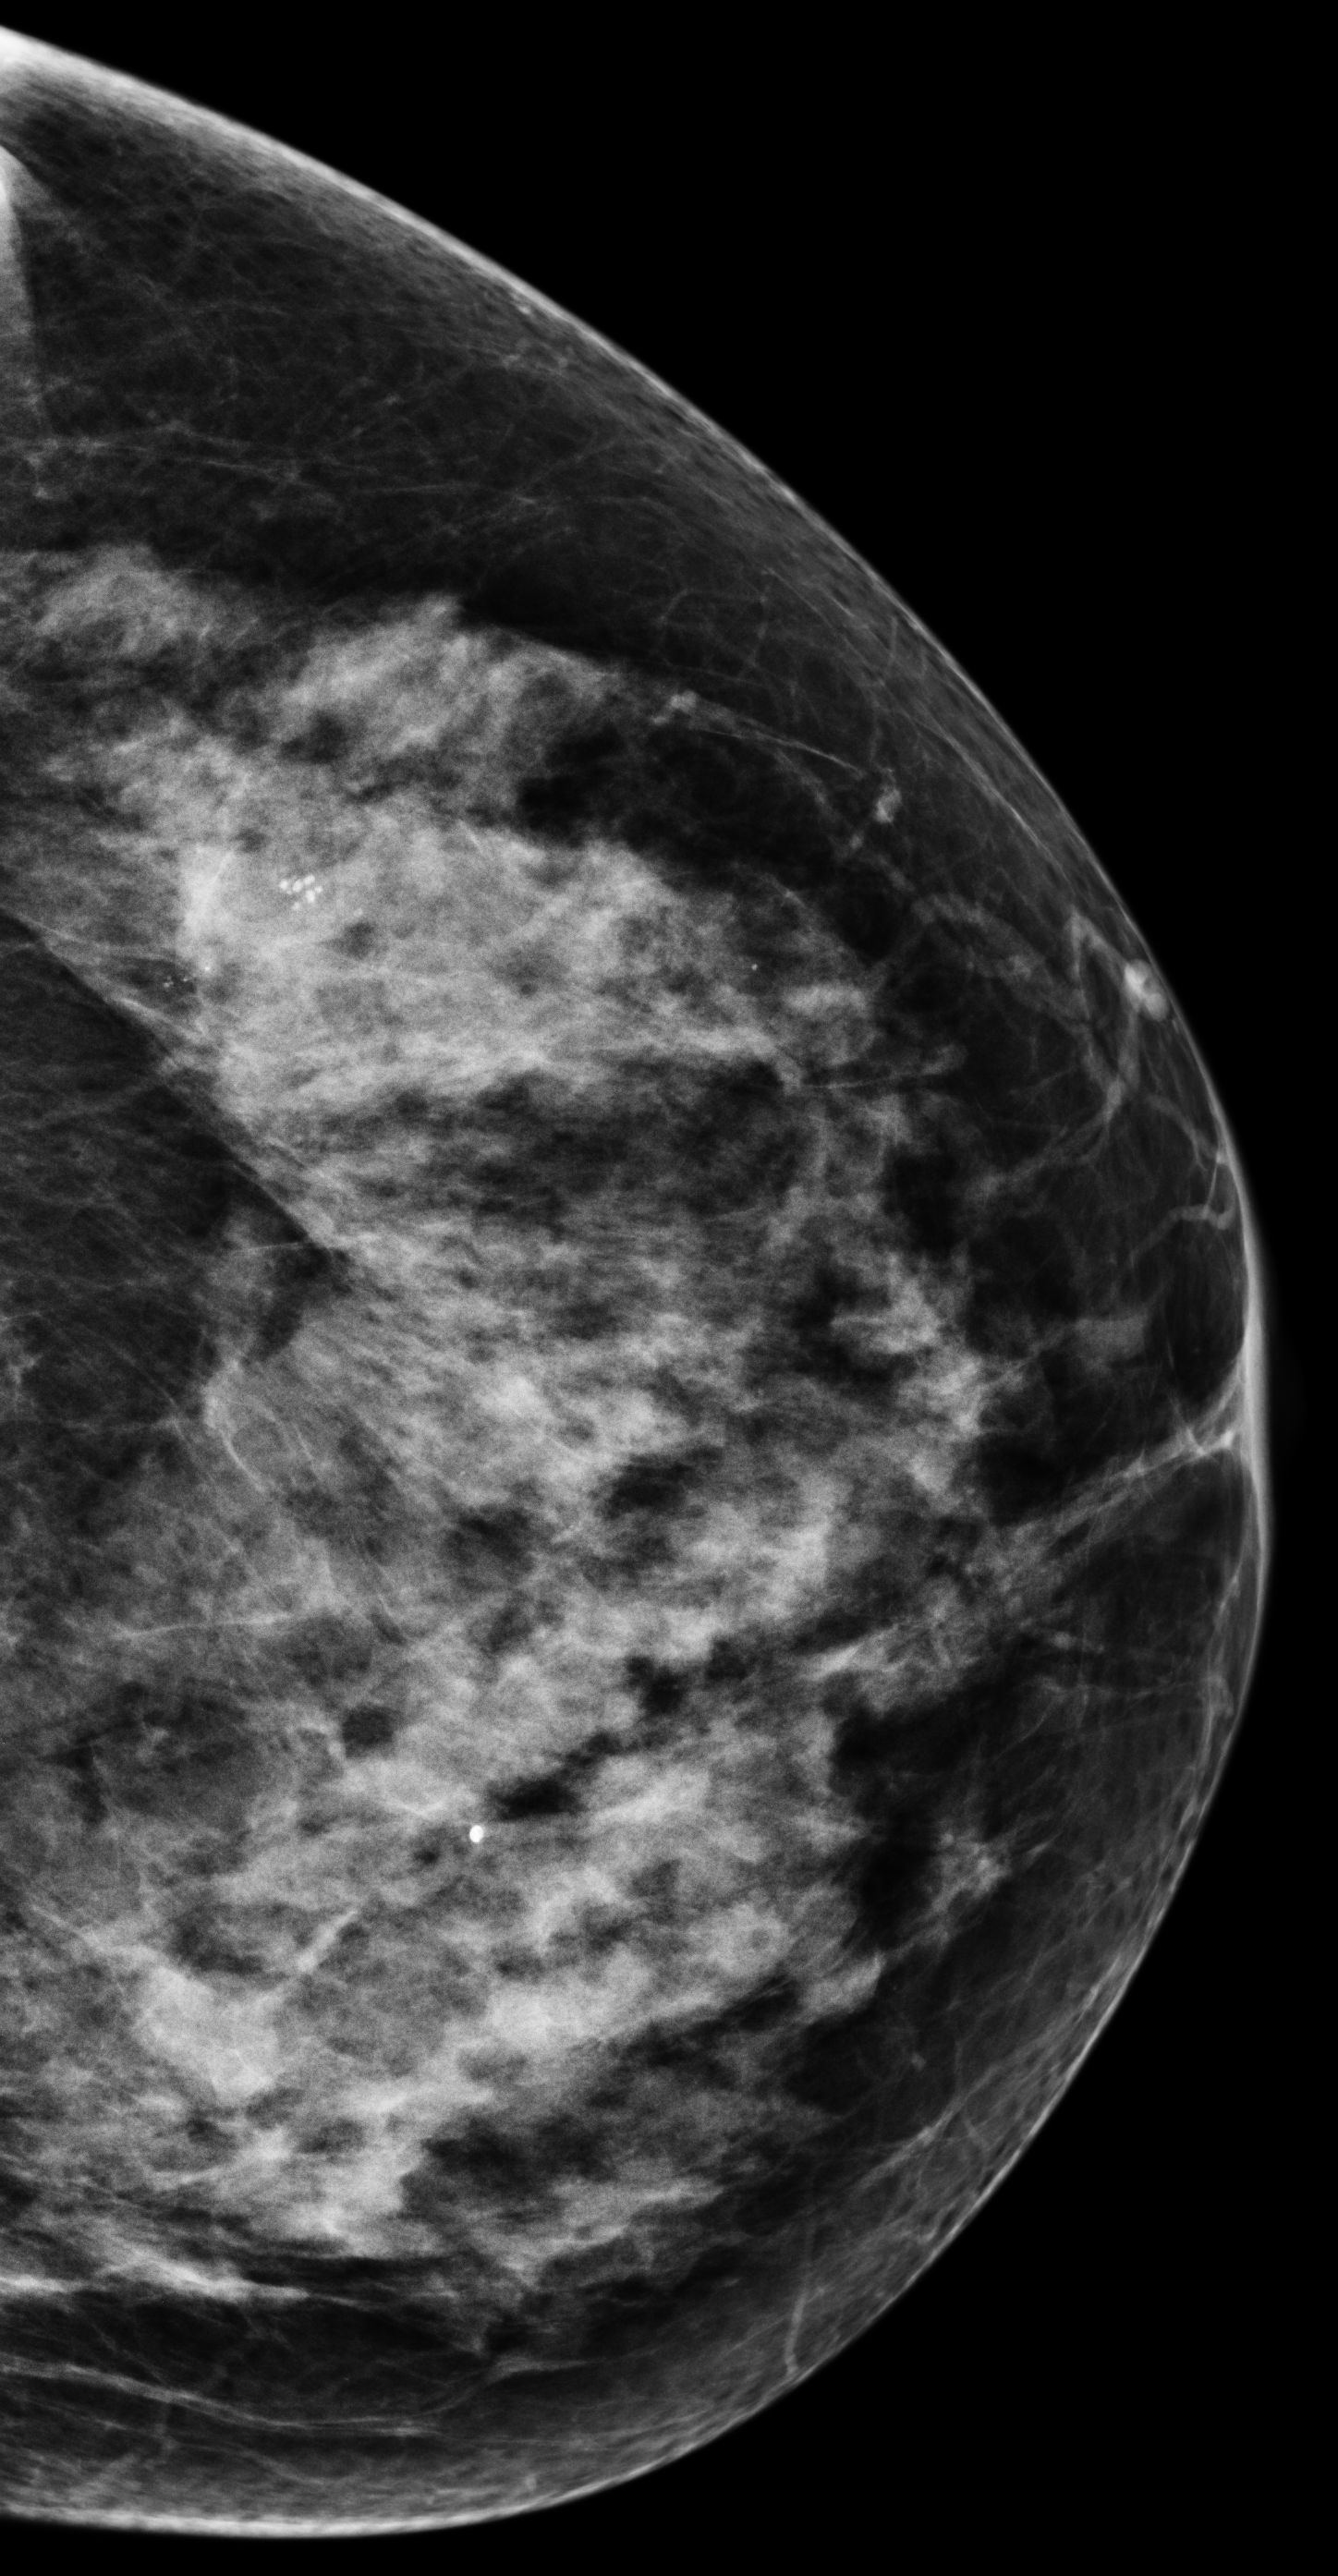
Left CC mammogram.
Acquired on a Hologic unit.
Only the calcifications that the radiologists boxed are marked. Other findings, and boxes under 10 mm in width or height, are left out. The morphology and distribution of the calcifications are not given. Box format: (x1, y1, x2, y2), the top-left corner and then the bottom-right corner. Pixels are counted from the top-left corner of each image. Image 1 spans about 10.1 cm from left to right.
The radiologists marked microcalcifications in image 1: (161, 855, 347, 990).
The box measures about 14 x 10 mm (width x height).
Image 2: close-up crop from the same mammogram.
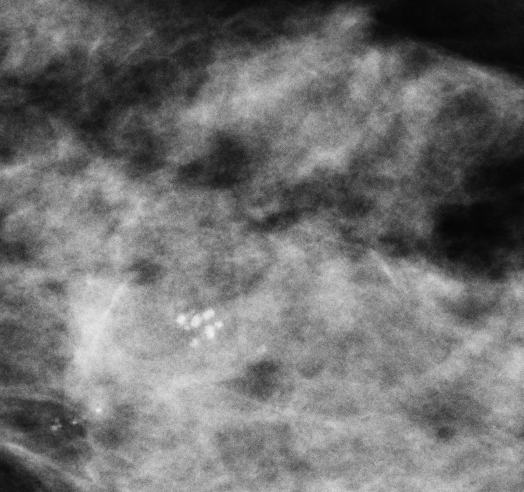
The marked calcifications lie within (48, 287, 250, 434) in image 2.